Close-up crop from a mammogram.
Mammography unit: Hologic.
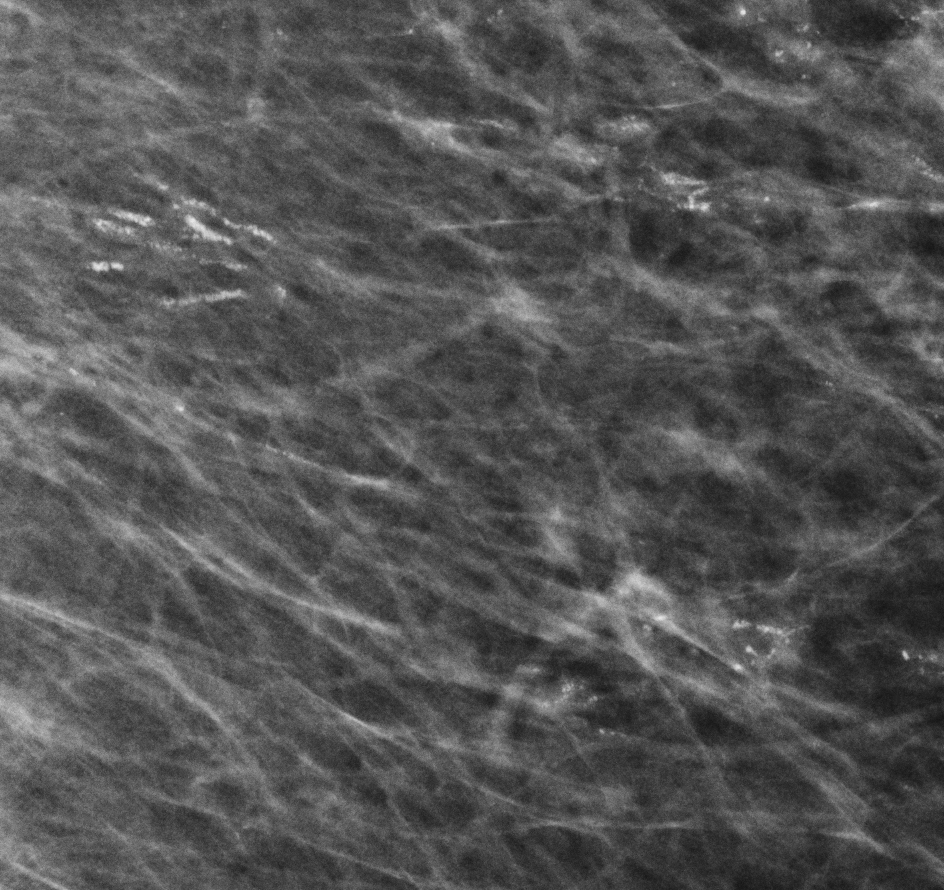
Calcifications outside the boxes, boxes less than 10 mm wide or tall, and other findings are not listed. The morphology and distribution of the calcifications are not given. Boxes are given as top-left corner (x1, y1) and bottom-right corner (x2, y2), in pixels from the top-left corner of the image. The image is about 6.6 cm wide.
Marked microcalcifications: (x1=48, y1=92, x2=323, y2=443)
Box size (width x height): about 19 x 25 mm